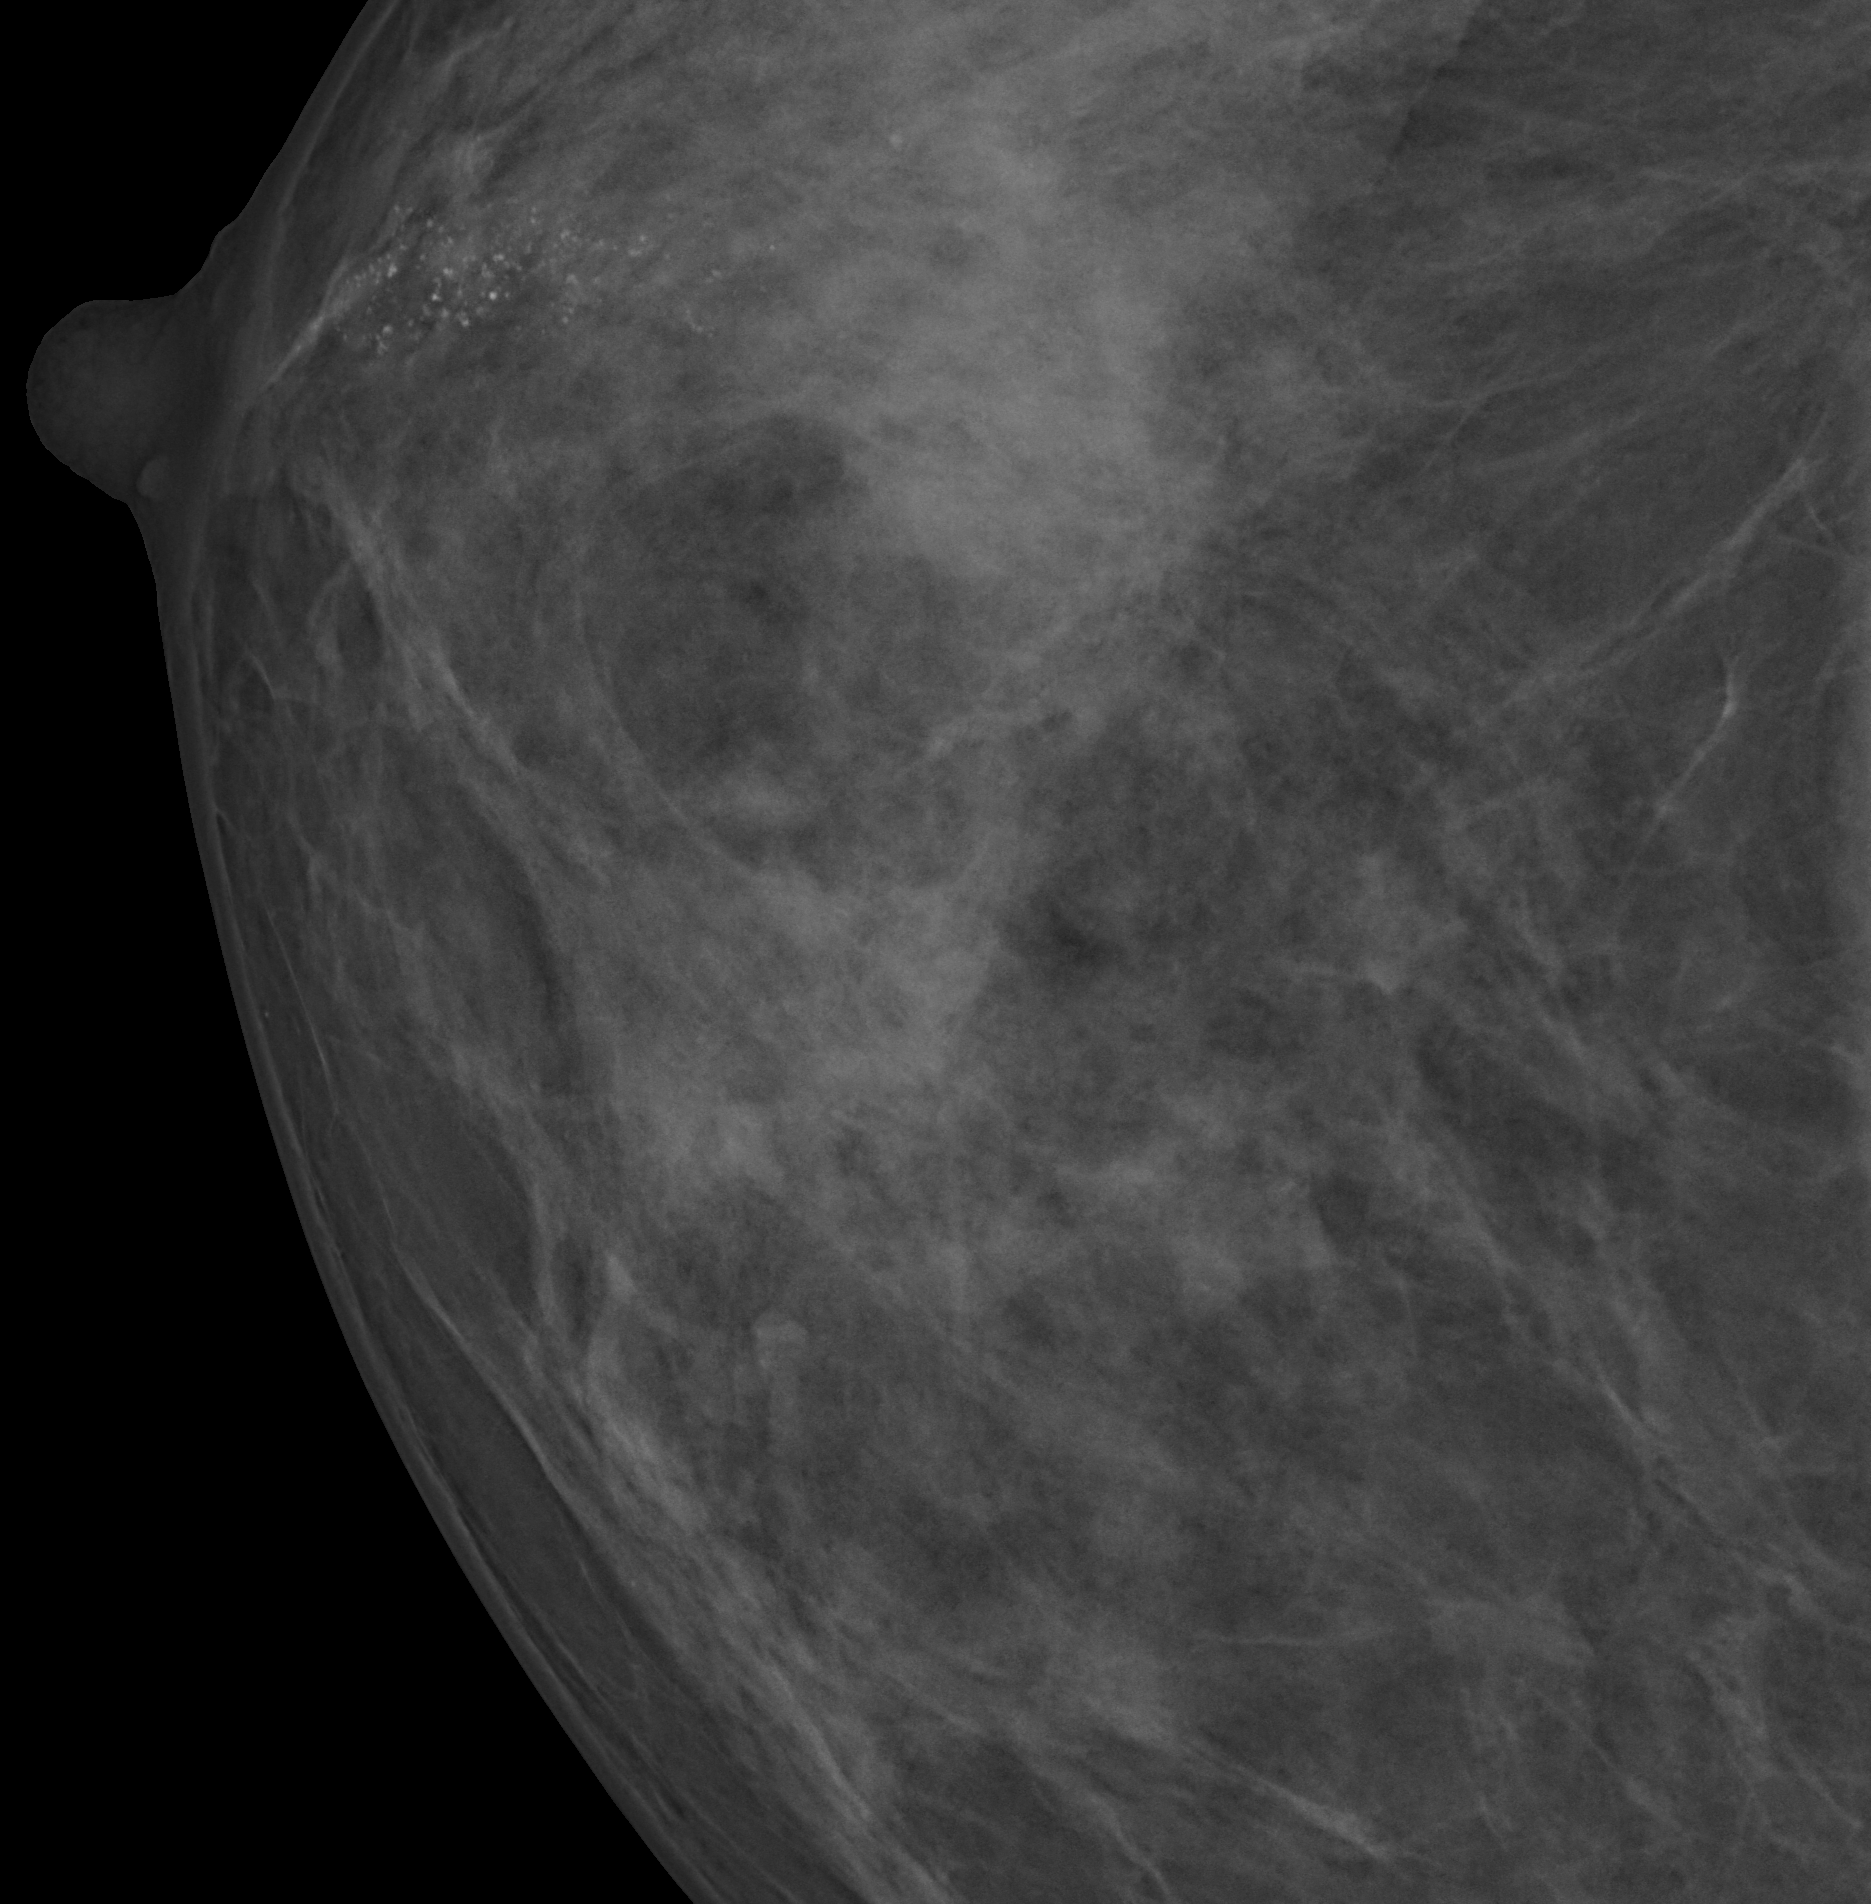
Close-up crop from a mammogram.
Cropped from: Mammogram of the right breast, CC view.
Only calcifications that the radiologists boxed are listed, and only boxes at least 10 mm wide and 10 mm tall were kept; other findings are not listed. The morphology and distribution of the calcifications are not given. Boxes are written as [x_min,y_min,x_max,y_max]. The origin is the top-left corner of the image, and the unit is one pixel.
{"finding": "calcifications", "boxes": [[263,179,832,409]]}